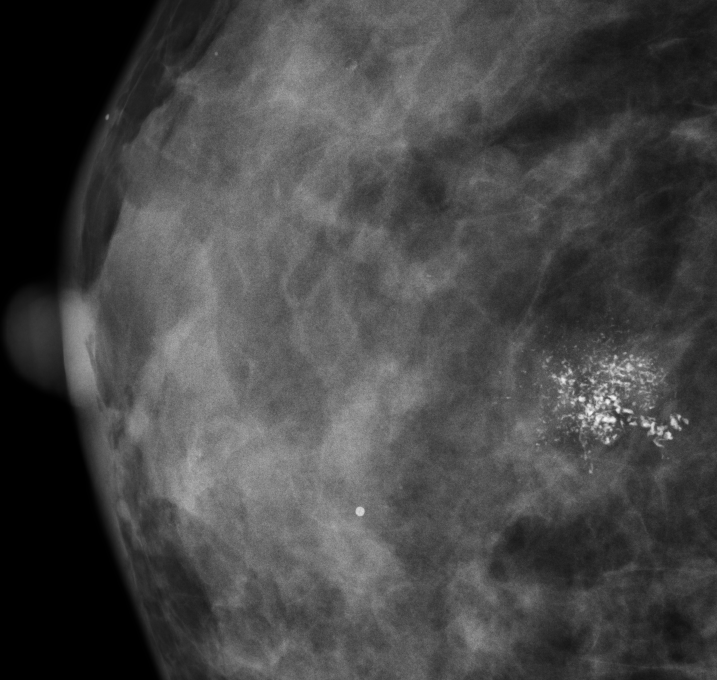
Close-up crop from a mammogram.
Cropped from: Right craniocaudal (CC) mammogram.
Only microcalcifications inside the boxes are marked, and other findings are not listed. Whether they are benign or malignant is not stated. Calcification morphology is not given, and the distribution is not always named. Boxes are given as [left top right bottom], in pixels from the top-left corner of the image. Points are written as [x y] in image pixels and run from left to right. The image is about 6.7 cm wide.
The radiologists marked a cluster of microcalcifications: [488 307 696 488].
The box measures about 20 x 17 mm (width x height).
115 individual microcalcifications are marked: [495 402], [500 372], [508 397], [521 386], [524 371], [532 350], [534 384], [537 444], [538 430], [543 351], [543 396], [543 421], [544 336], [544 366], [546 326], [546 443], [547 360], [548 404], [553 376], [556 439], [558 405], [560 391], [562 336], [562 417], [563 361], [563 380], [563 402], [566 394], [567 432], [570 371], [570 415], [572 381], [572 402], [574 440], [575 346], [576 328], [576 430], [577 321], [581 330], [581 399], [581 416], [582 384], [583 425], [584 370], [589 368], [589 406], [589 451], [590 358], [590 412], [590 471], [592 380], [595 391], [597 406], [597 419], [598 340], [598 372], [600 434], [601 398], [602 334], [603 365], [605 385], [605 419], [605 429], [606 358], [607 401], [607 441], [609 309], [612 318], [612 381], [612 390], [612 419], [613 365], [613 397], [615 356], [615 436], [618 382], [618 409], [619 429], [620 331], [620 368], [622 423], [624 353], [626 383], [627 321], [627 396], [628 330], [628 367], [628 411], [629 419], [631 356], [632 423], [633 378], [634 402], [640 365], [640 391], [644 424], [646 373], [650 407], [651 381], [652 424], [652 431], [654 376], [654 384], [656 356], [657 396], [657 444], [660 432], [662 369], [662 379], [662 456], [668 458], [669 436], [673 421], [679 416], [687 421].